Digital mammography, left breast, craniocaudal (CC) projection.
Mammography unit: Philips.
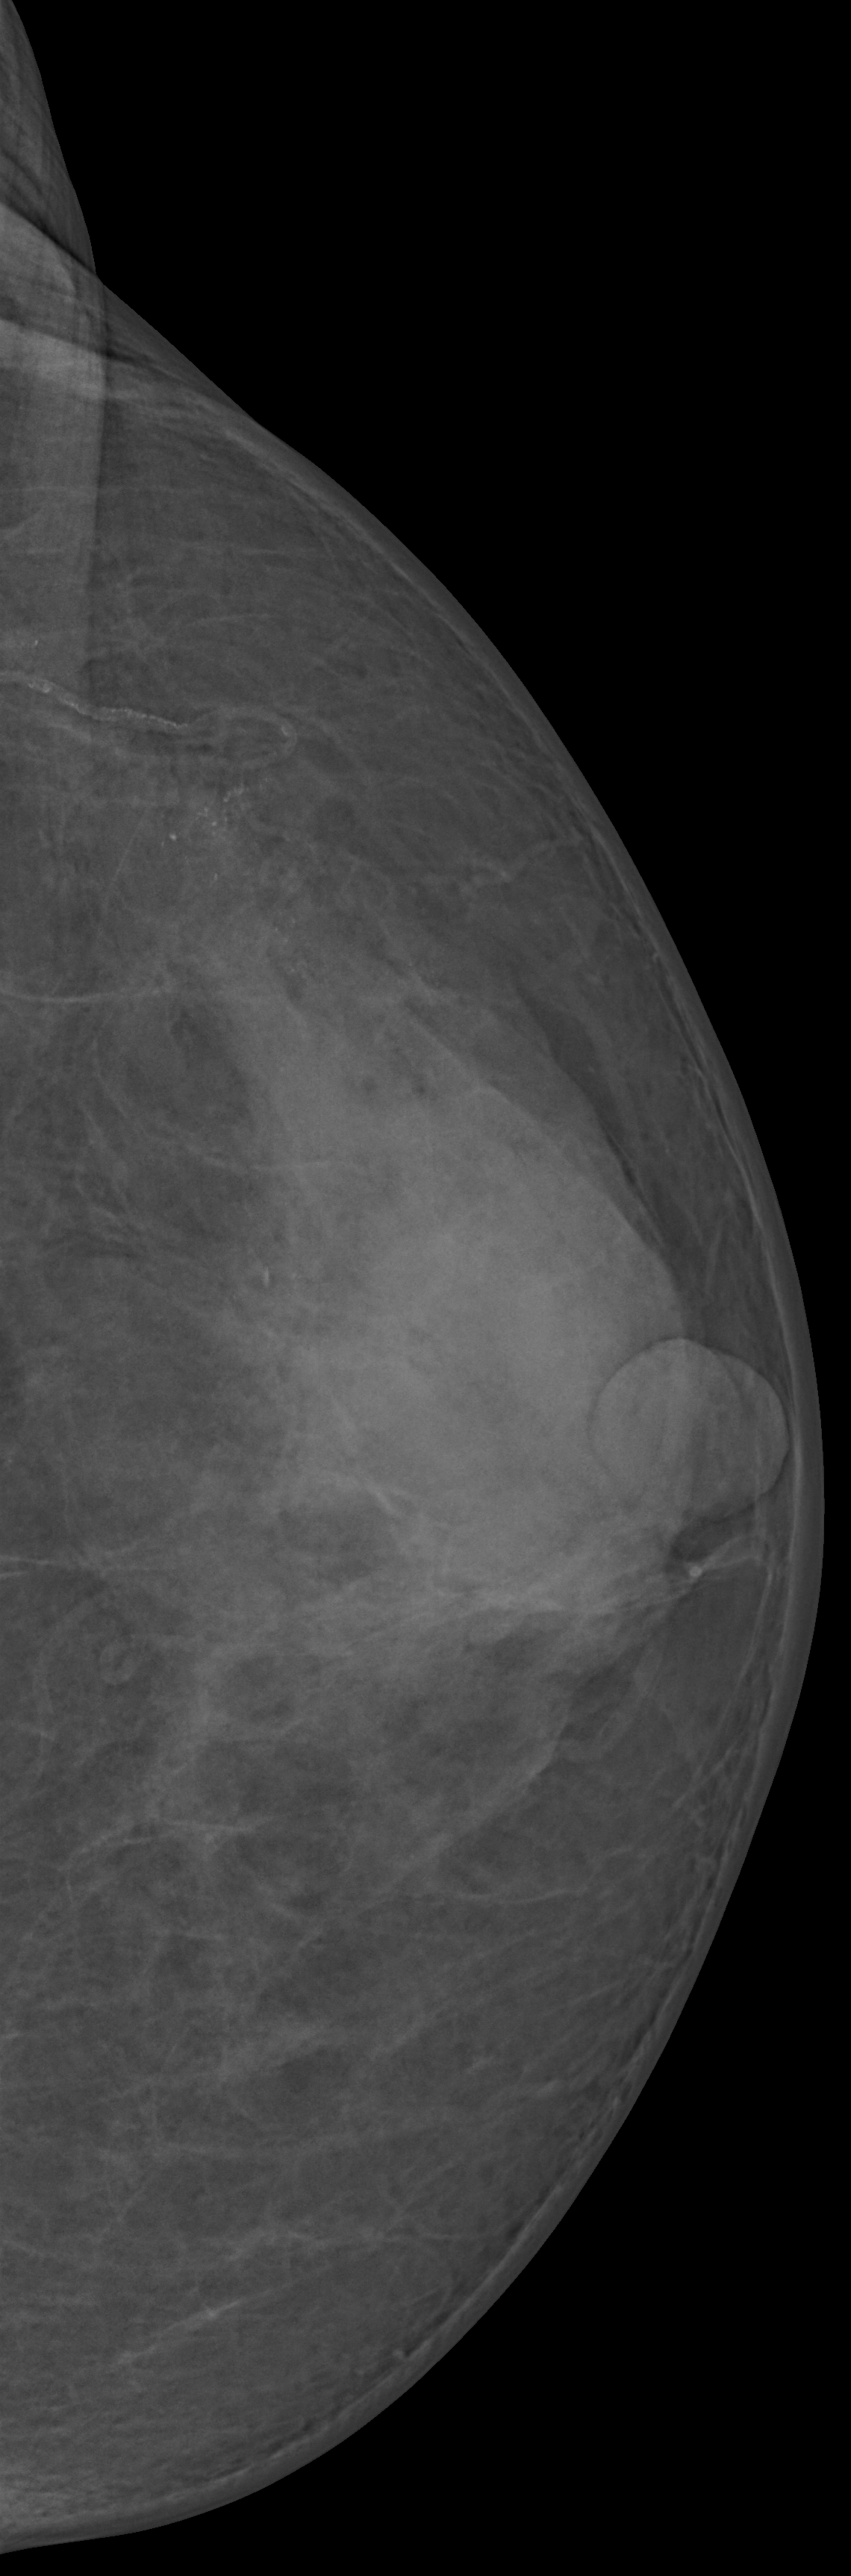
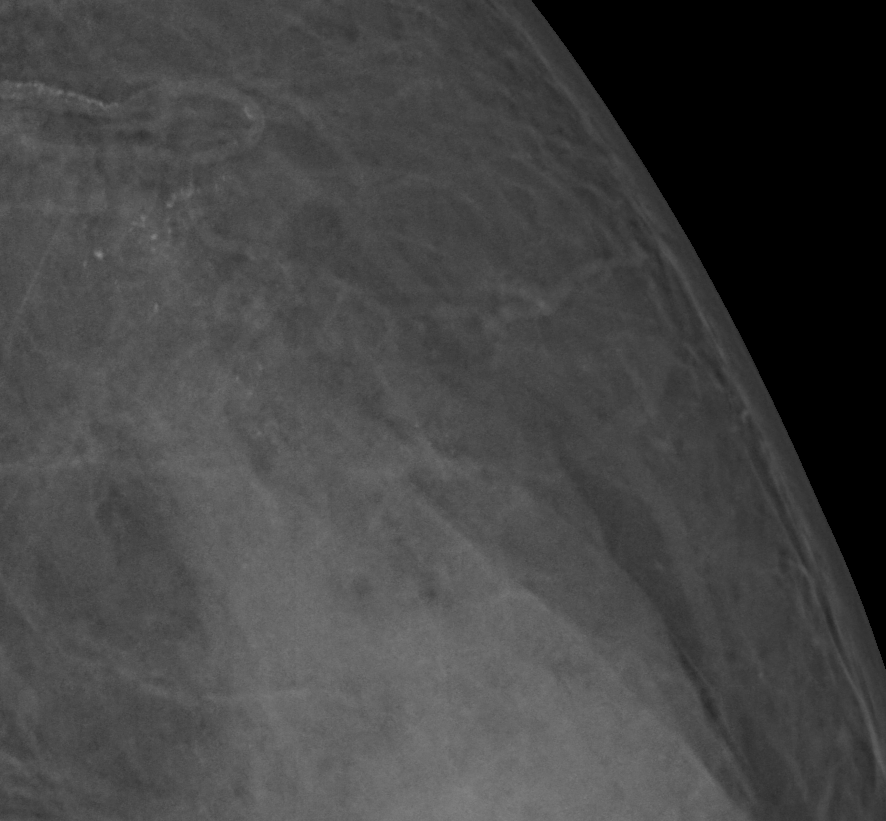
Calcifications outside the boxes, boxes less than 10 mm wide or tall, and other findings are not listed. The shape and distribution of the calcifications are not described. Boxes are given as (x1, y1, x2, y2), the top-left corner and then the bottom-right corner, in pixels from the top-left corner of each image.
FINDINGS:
Microcalcifications are marked in image 1 (one box): (143, 769, 339, 988).
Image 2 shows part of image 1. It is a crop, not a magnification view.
Within this crop (image 2) the box around the marked calcifications lies at (59, 164, 321, 457).